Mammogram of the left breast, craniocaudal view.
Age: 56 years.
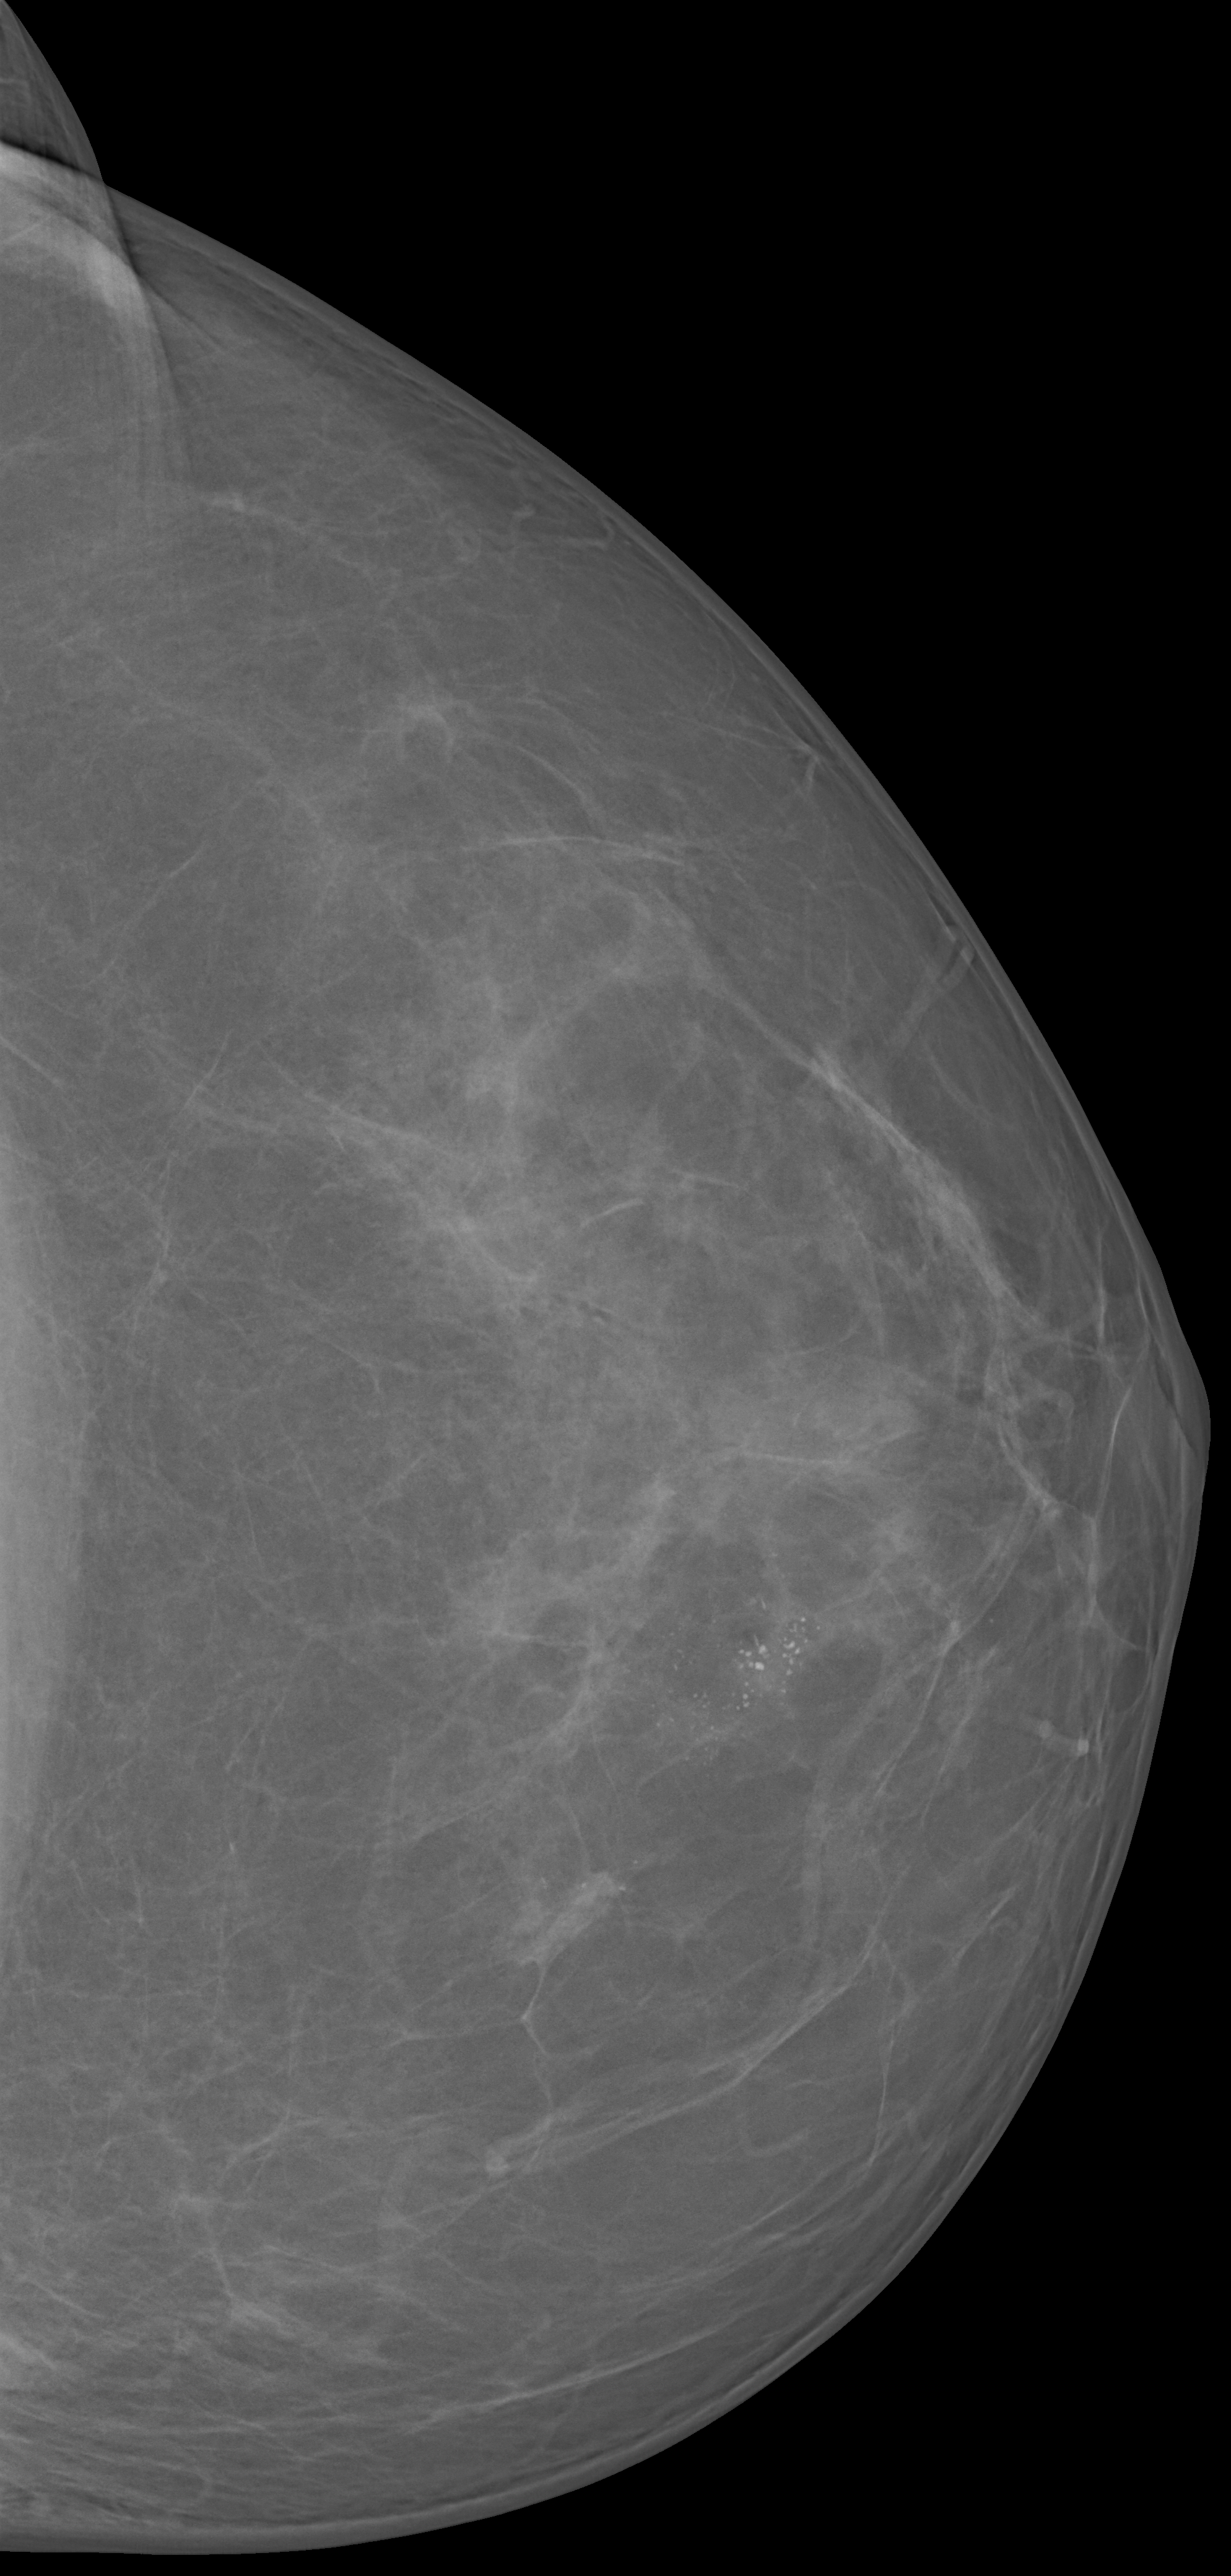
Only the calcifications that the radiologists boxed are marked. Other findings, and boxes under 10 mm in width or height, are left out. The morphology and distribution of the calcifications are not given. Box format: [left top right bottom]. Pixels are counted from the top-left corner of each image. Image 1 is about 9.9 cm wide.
Microcalcifications are marked in image 1 (one box): [461 1537 847 1974].
The box measures about 31 x 35 mm (width x height).
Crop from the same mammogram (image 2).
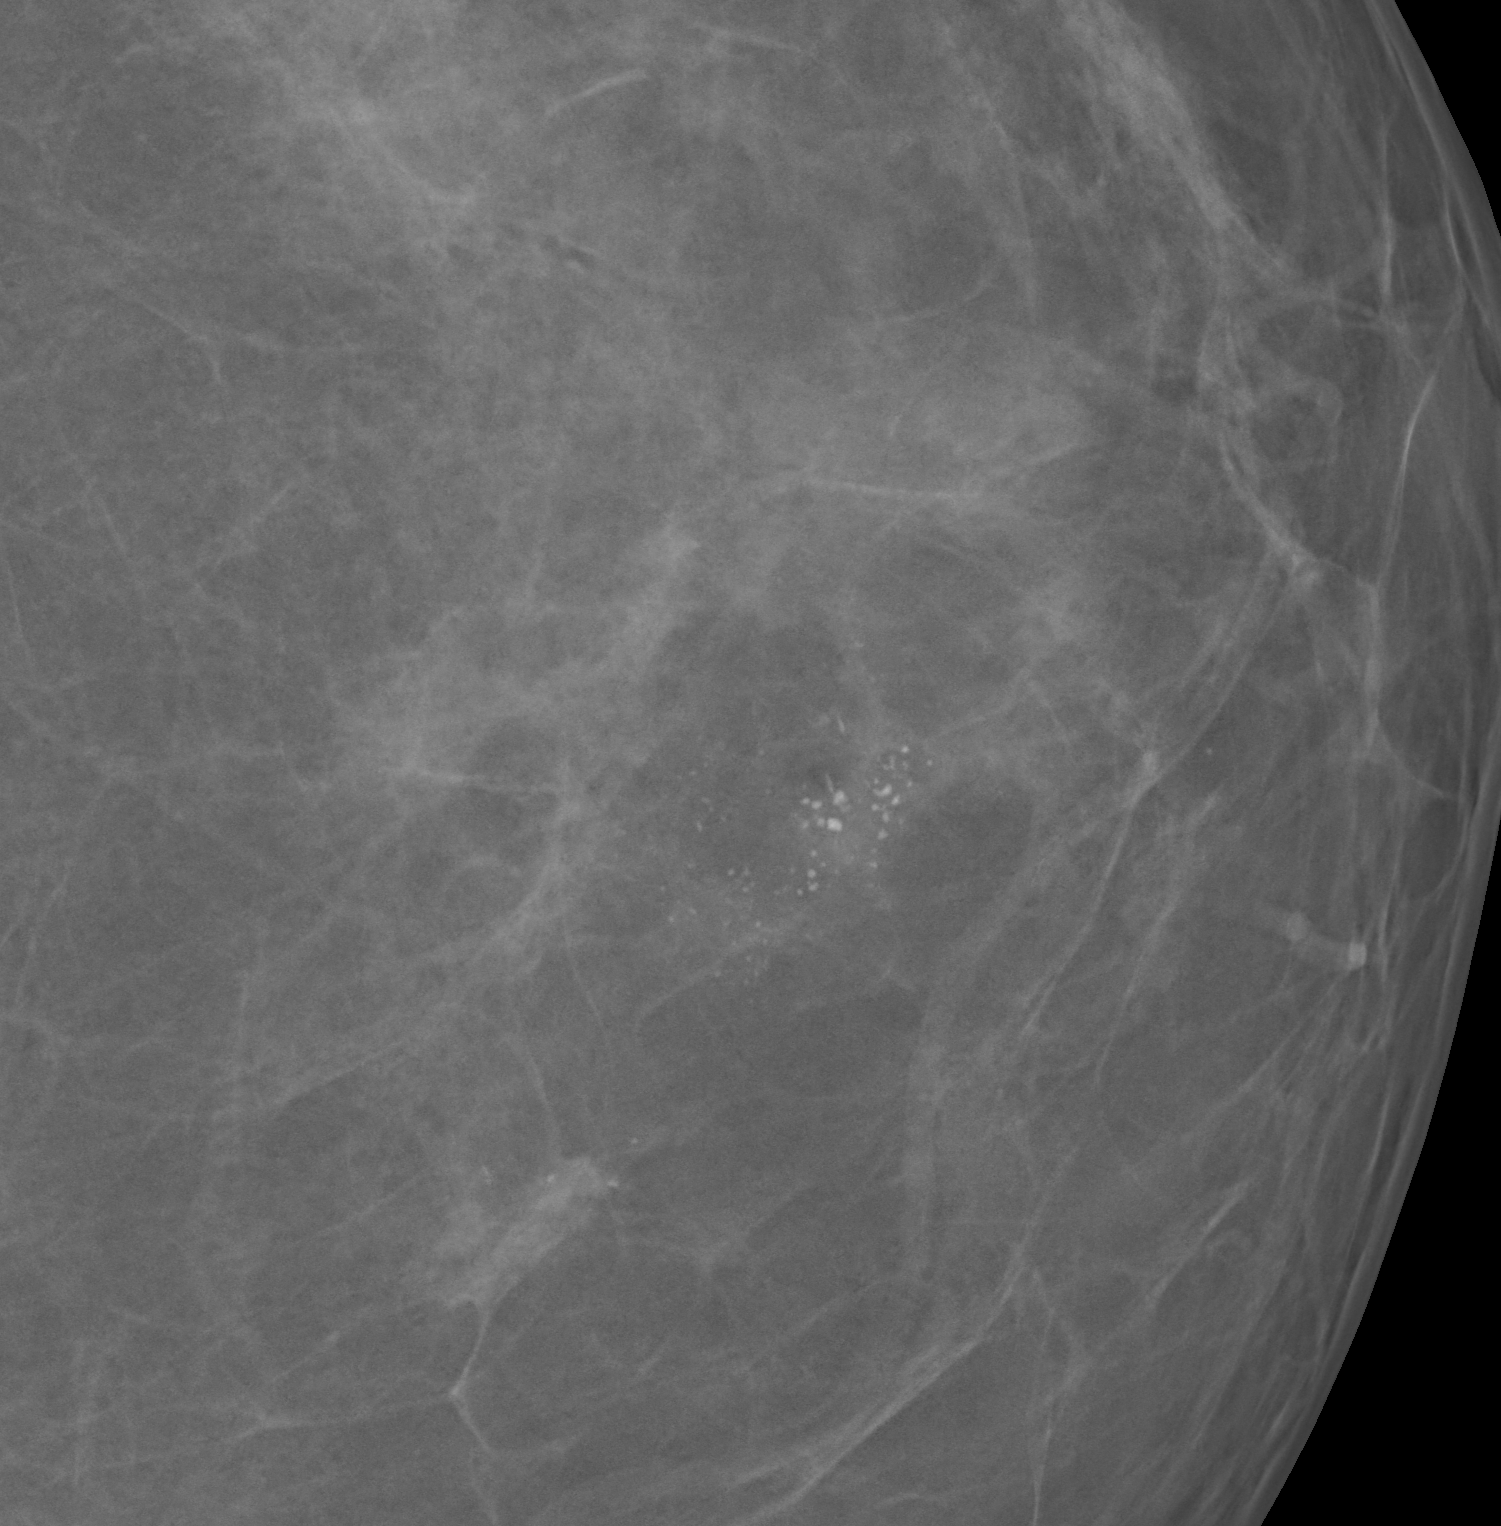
In image 2, one box marks microcalcifications, at [352 616 976 1322].